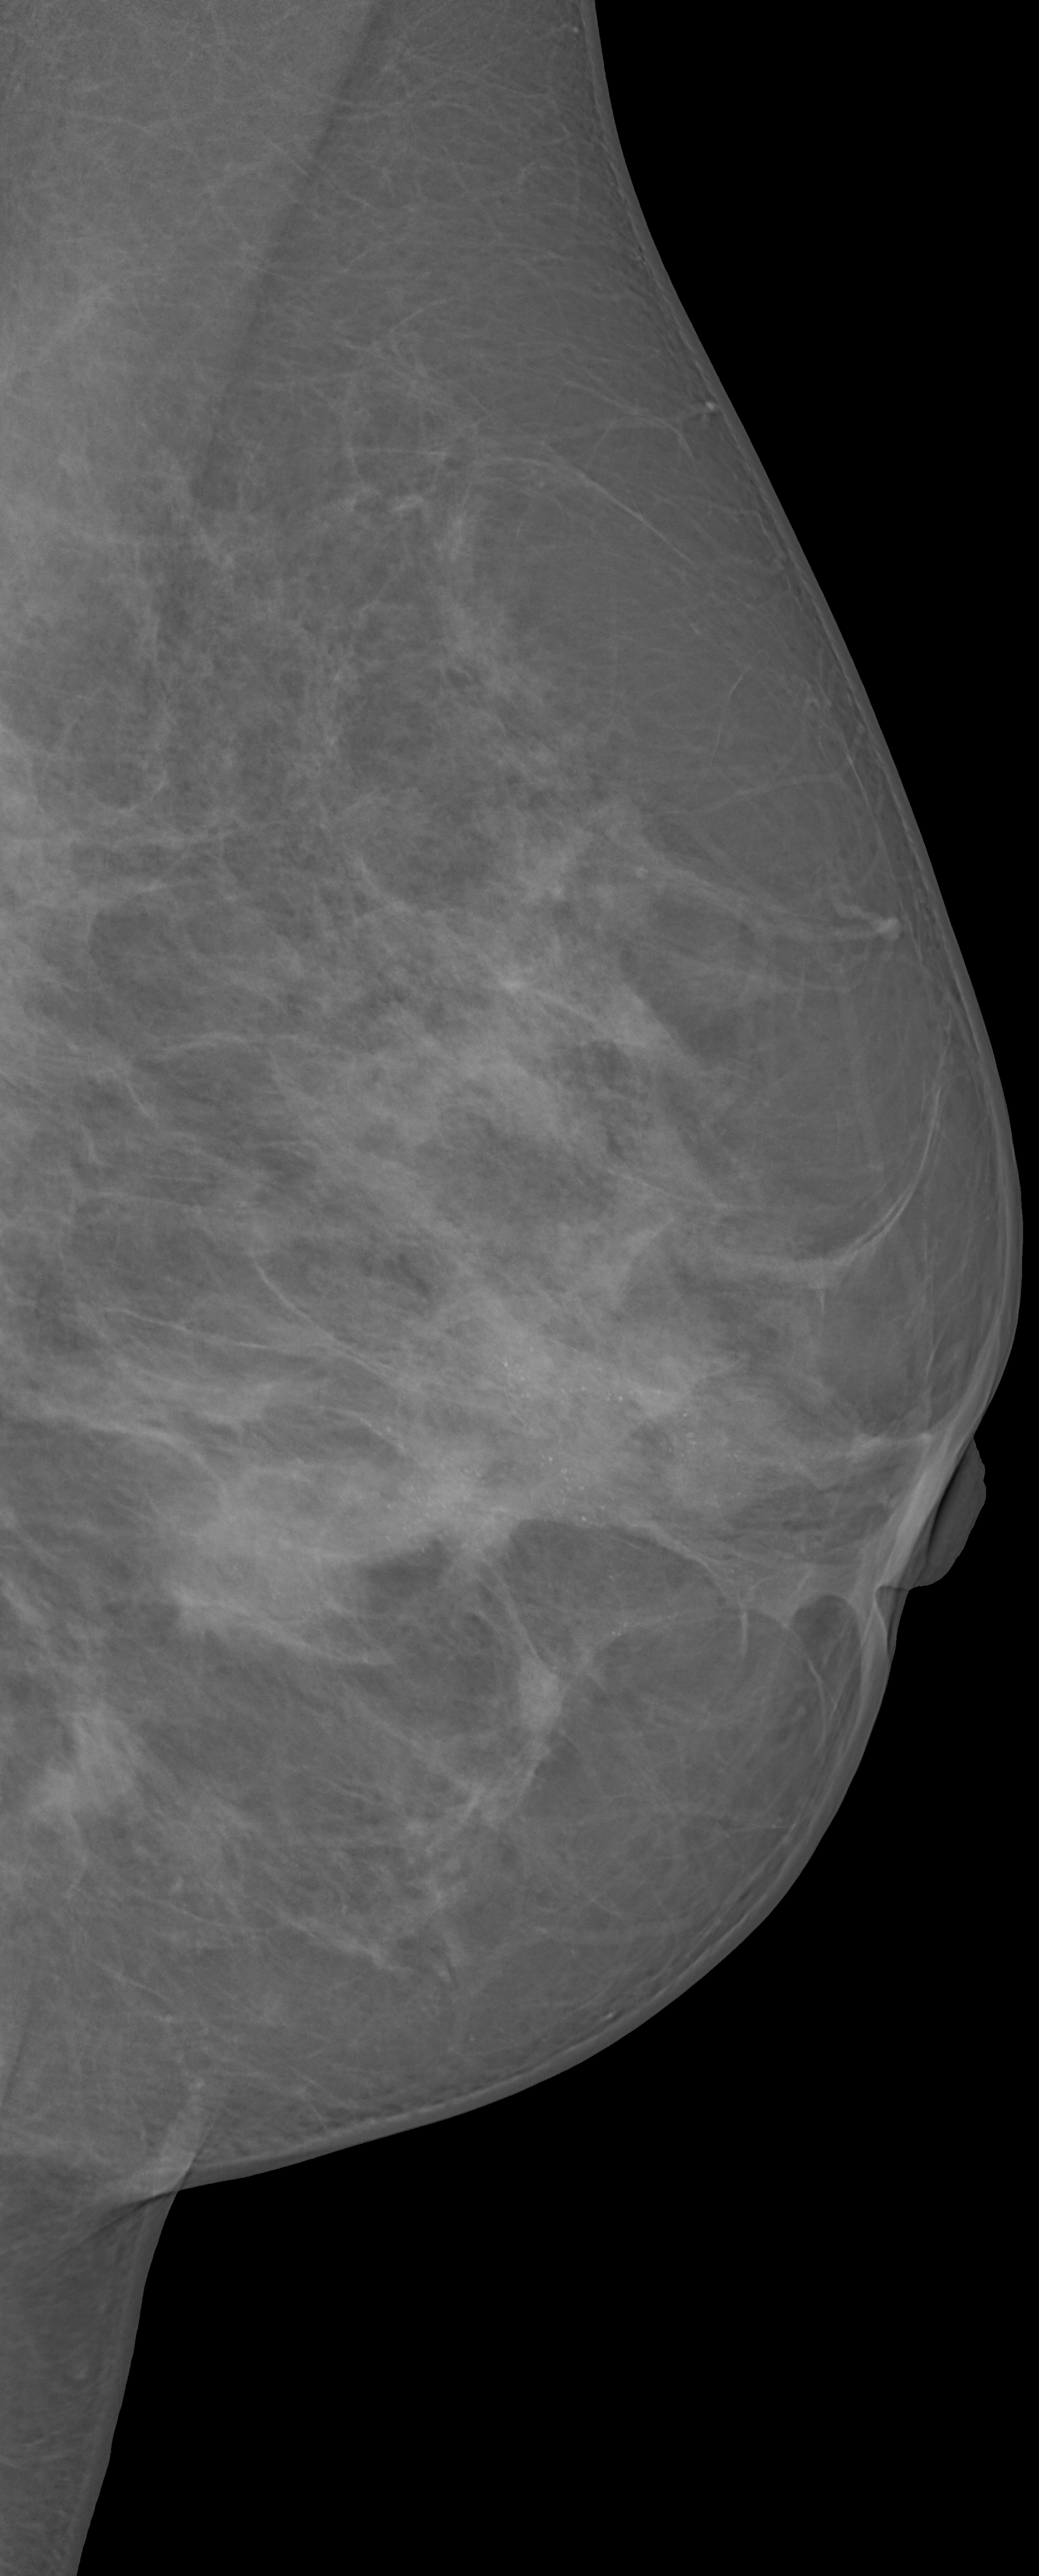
Mammogram of the left breast, mediolateral oblique (MLO) view.
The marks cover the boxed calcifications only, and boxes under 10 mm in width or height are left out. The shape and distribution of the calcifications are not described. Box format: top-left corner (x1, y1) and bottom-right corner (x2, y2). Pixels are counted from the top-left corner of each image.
Marked calcifications in image 1: {"x1": 354, "y1": 1338, "x2": 738, "y2": 1559}
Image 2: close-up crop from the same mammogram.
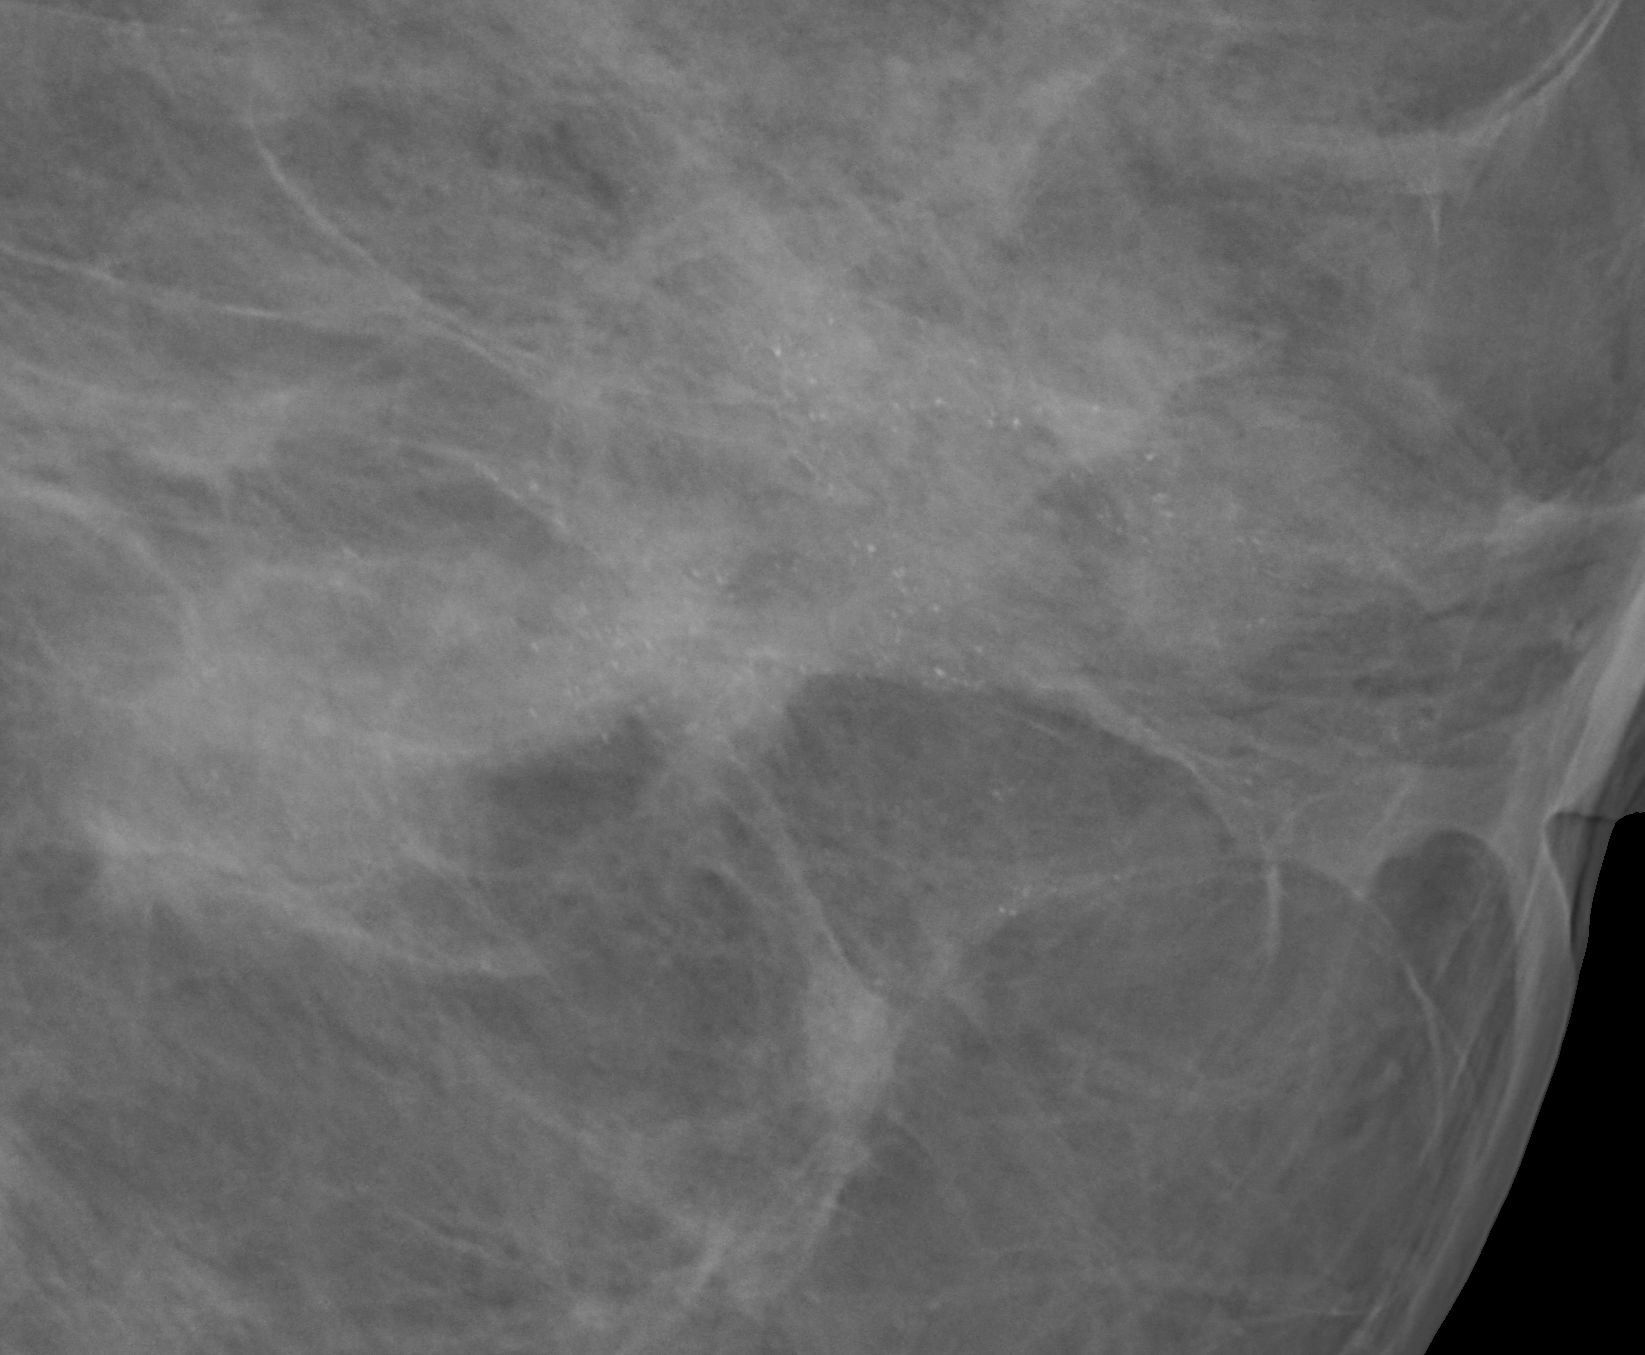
Marked calcifications in image 2: {"x1": 461, "y1": 296, "x2": 1260, "y2": 756}